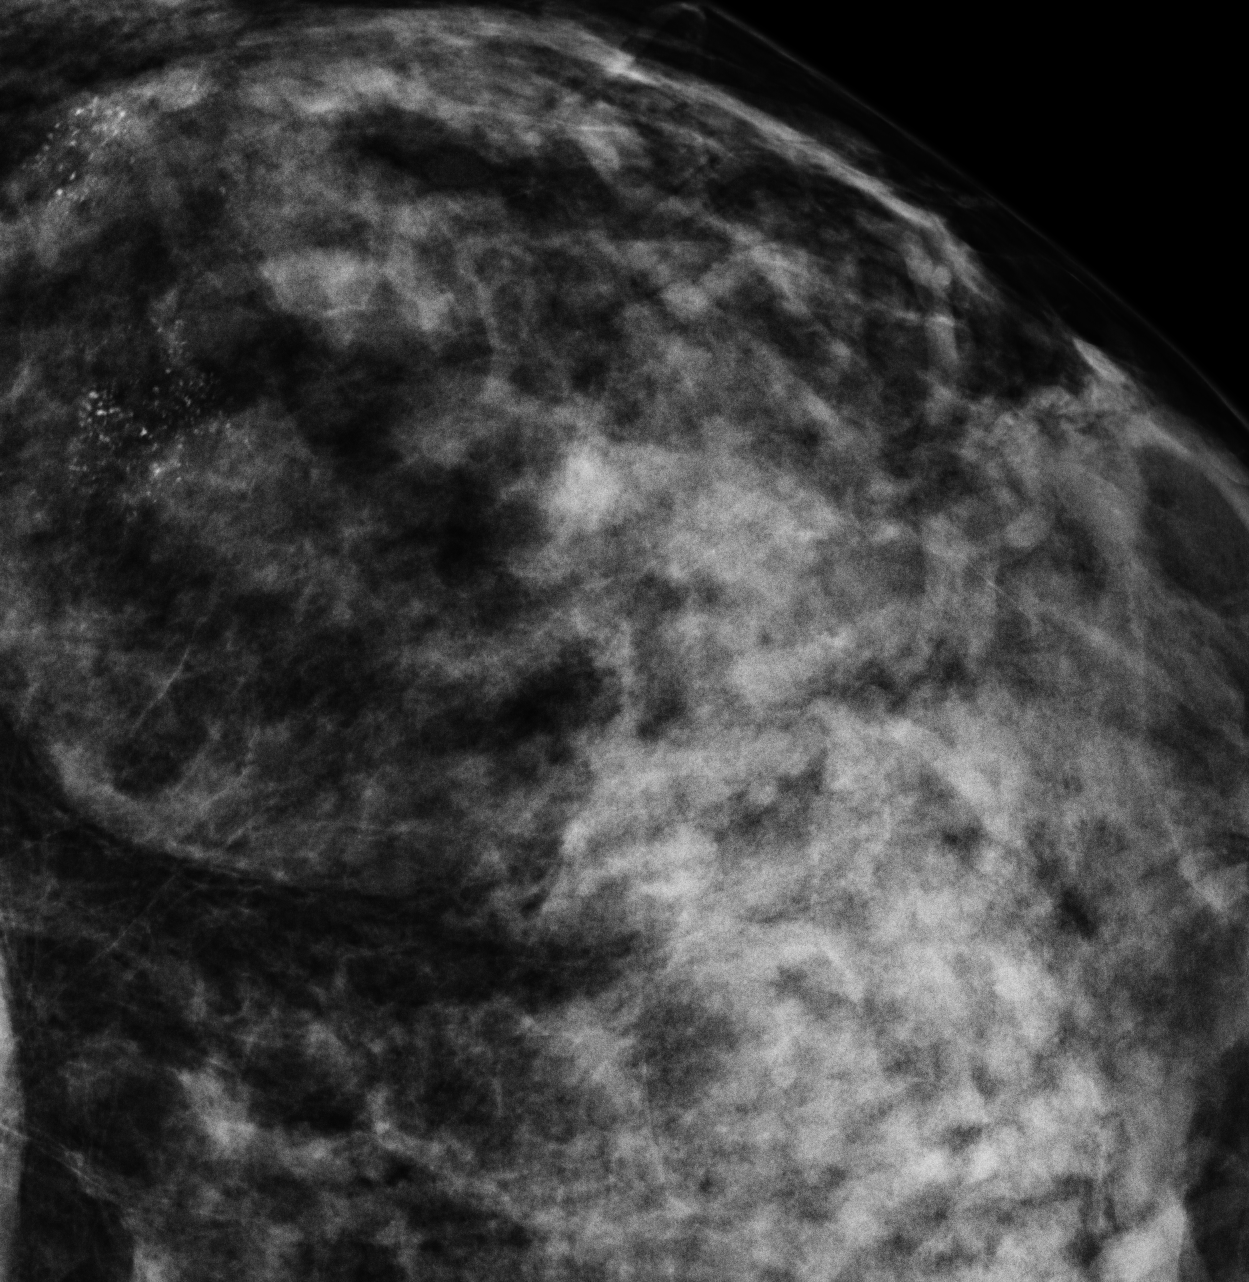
Close-up crop from a mammogram.
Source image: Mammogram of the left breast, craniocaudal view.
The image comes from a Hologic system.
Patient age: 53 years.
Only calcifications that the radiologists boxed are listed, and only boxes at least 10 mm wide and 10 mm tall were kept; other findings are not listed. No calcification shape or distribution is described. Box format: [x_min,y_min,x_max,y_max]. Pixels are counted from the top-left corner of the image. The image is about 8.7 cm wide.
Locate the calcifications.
Marked: calcifications, at [0,79,276,552].
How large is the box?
Size of the box: about 19 x 33 mm (width x height).